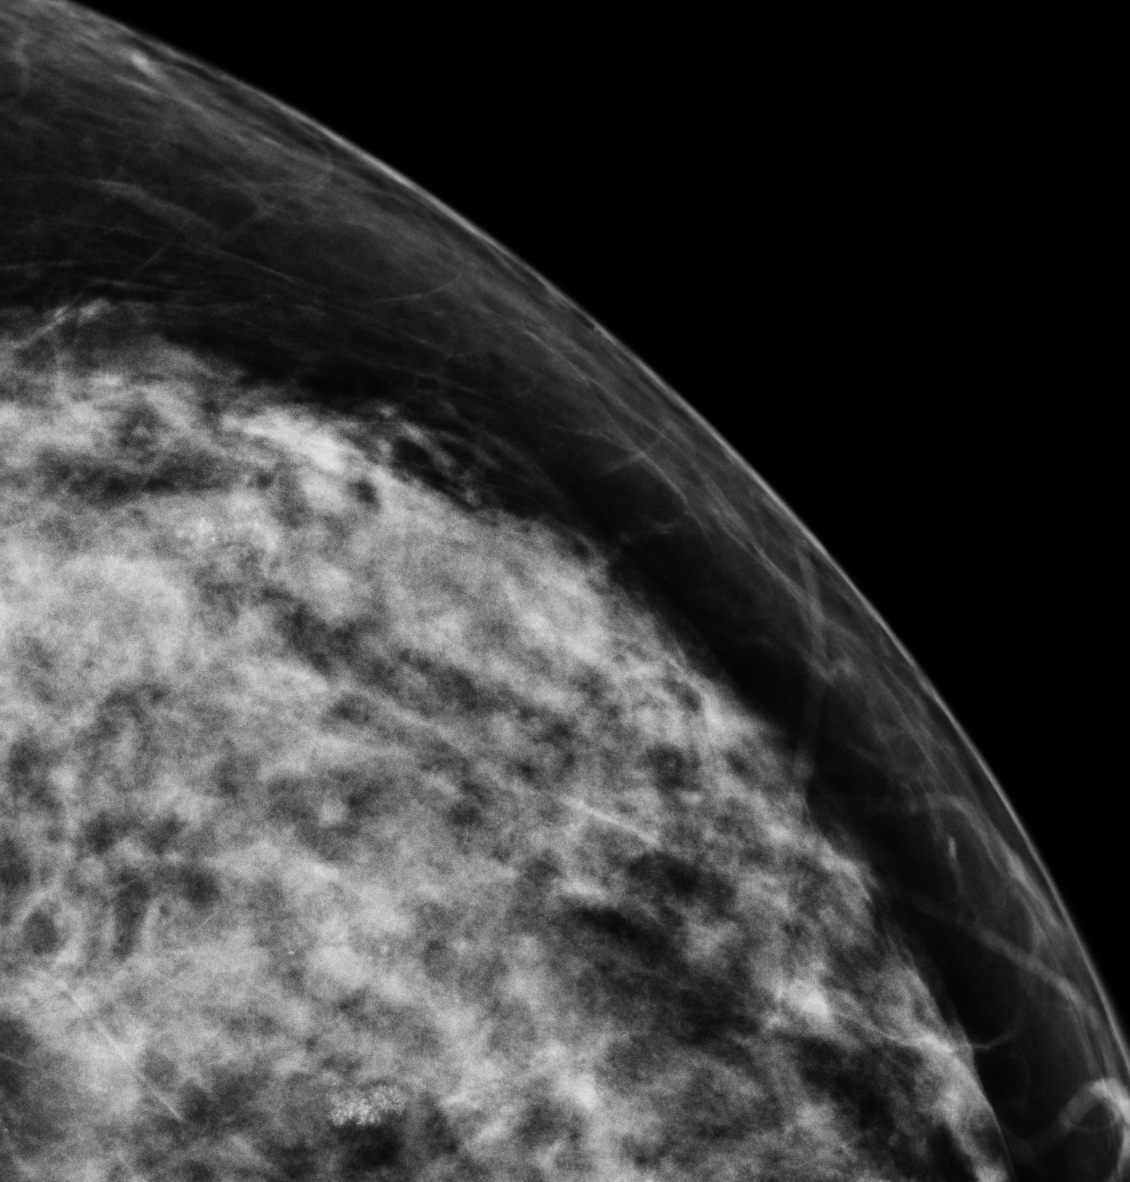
Part of a mammogram, cropped from the full view.
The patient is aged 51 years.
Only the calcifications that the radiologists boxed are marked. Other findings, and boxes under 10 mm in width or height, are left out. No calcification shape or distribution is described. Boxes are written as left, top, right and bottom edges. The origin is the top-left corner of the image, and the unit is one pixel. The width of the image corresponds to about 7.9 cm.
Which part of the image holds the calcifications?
Microcalcifications are marked (one box): (left=145, top=813, right=439, bottom=1150).
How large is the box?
Size of the box: about 21 x 24 mm (width x height).